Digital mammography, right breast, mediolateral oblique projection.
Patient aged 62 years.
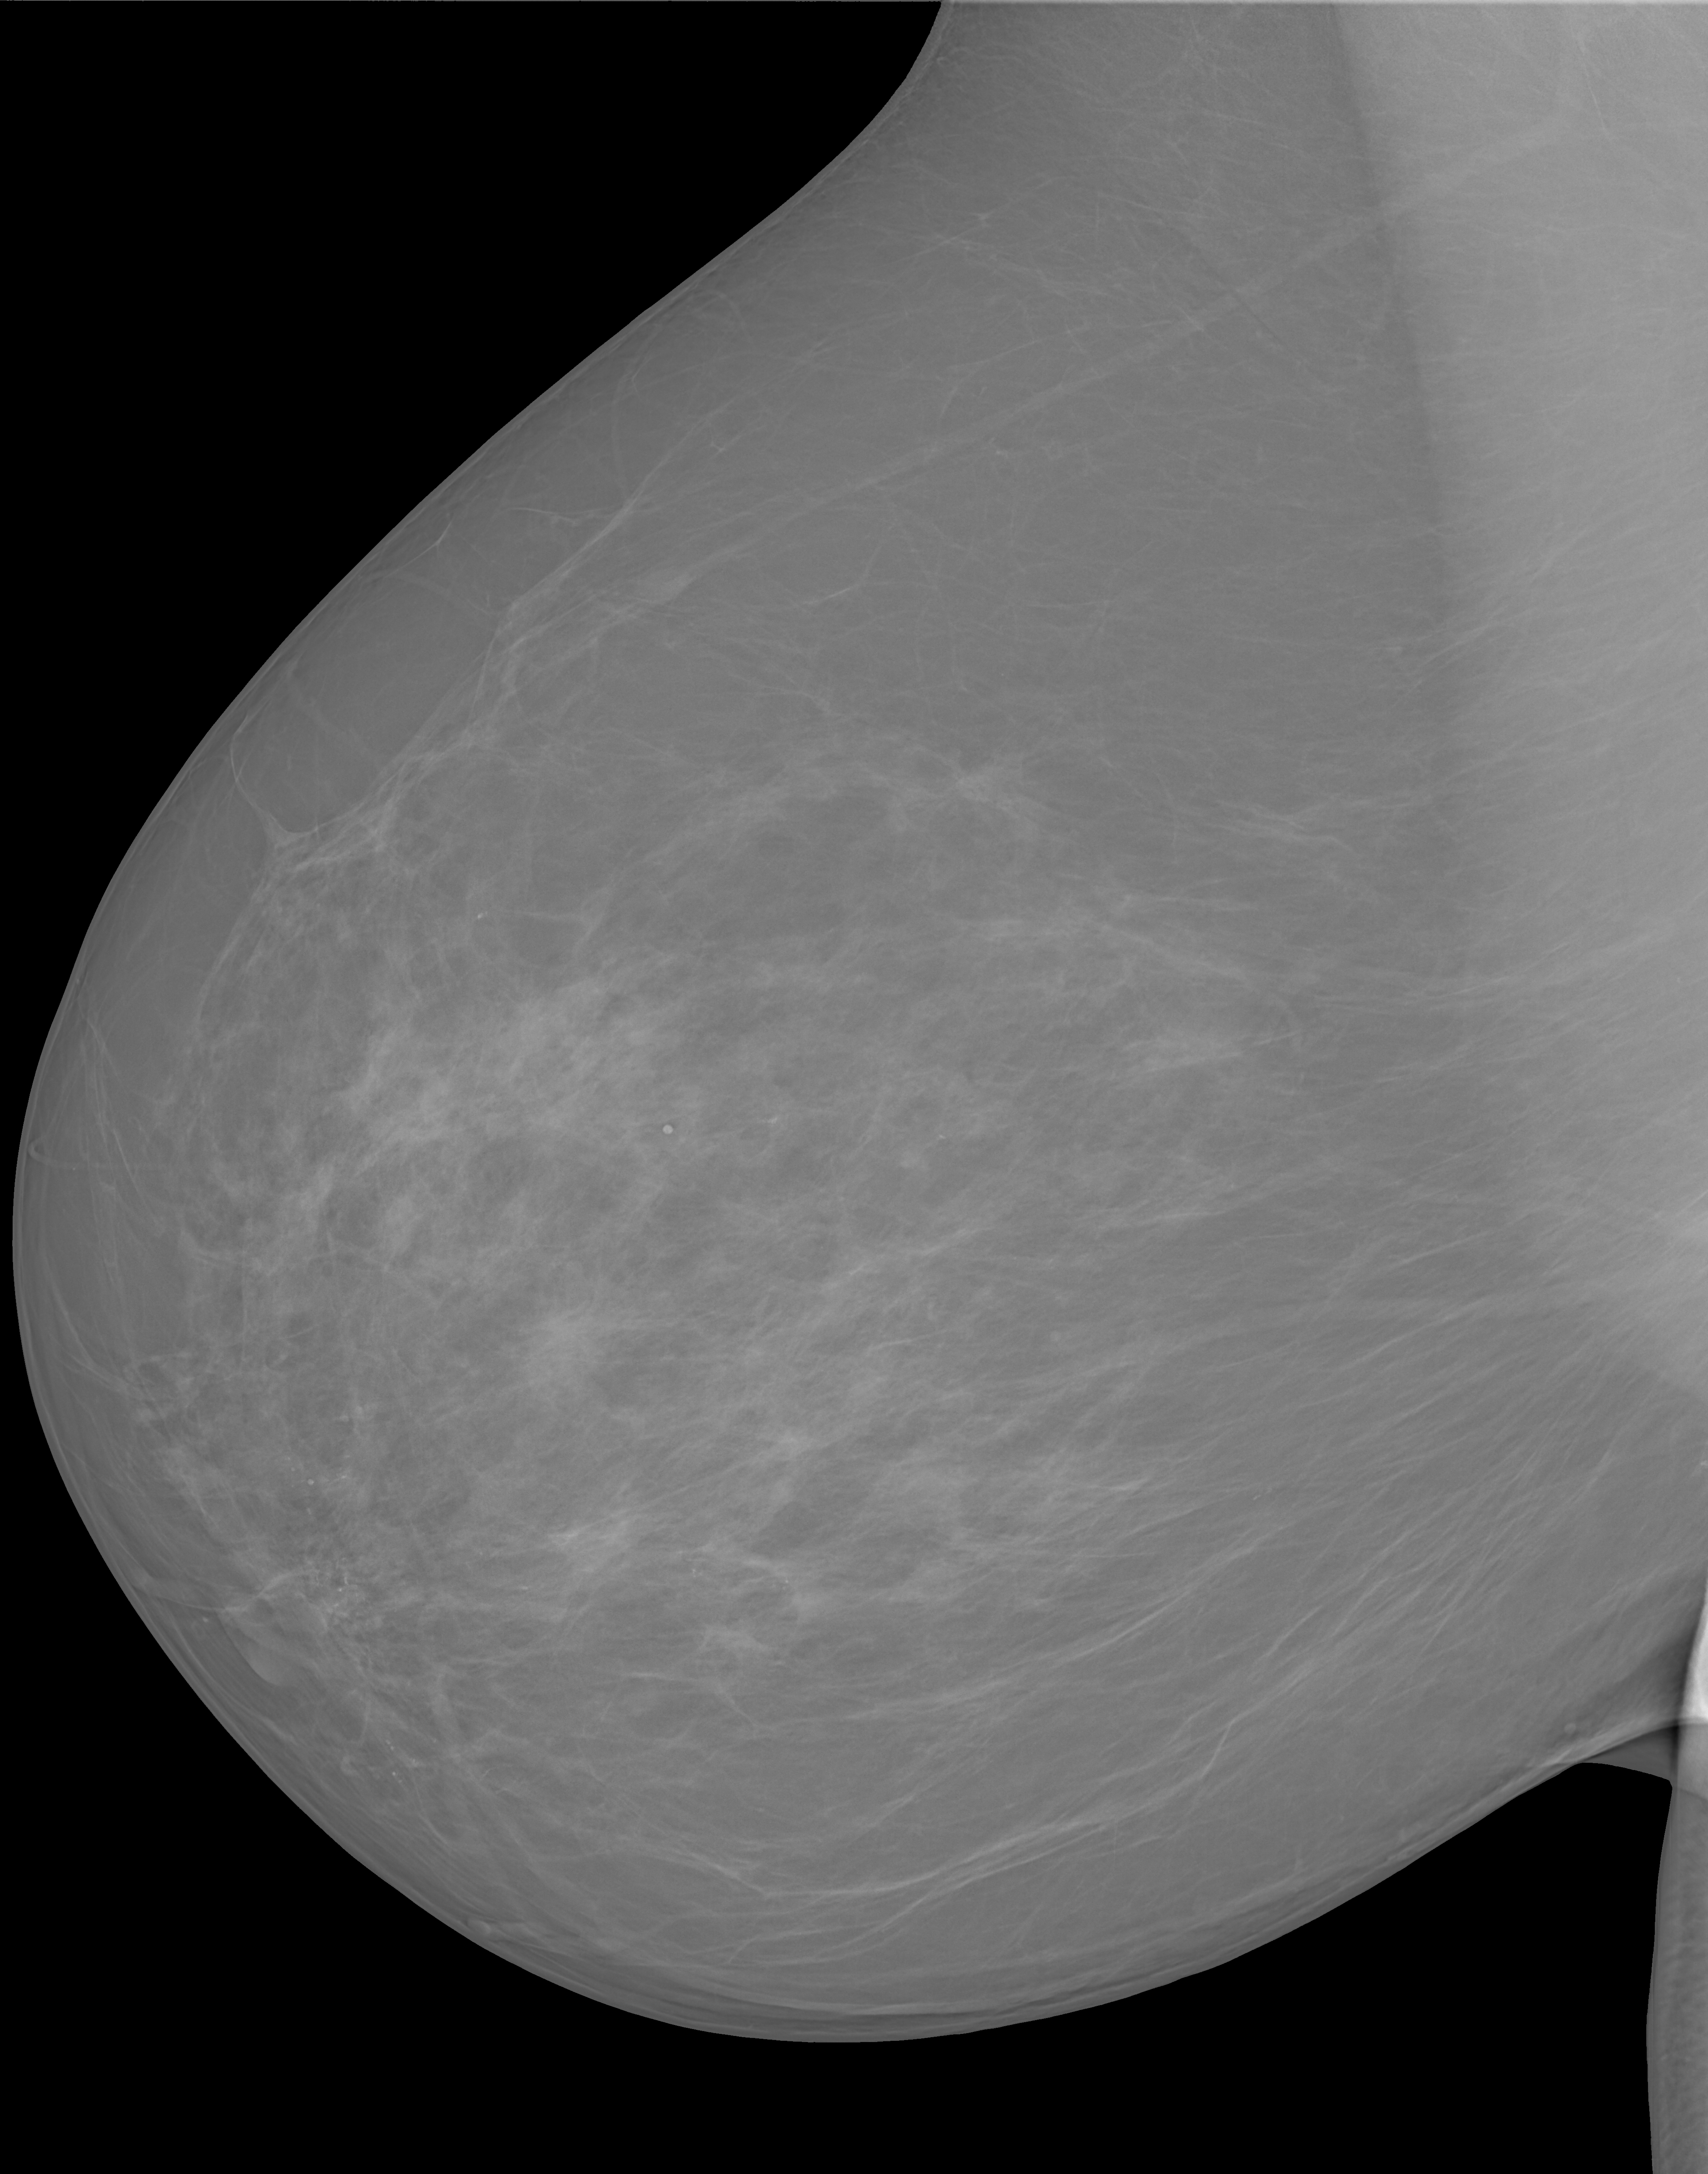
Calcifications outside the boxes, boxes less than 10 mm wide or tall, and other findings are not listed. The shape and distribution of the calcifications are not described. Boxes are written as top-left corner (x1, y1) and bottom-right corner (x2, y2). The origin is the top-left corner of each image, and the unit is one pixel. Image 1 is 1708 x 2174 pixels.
{"image": 1, "finding": "microcalcifications", "boxes": [{"x1": 250, "y1": 1439, "x2": 420, "y2": 1784}]}
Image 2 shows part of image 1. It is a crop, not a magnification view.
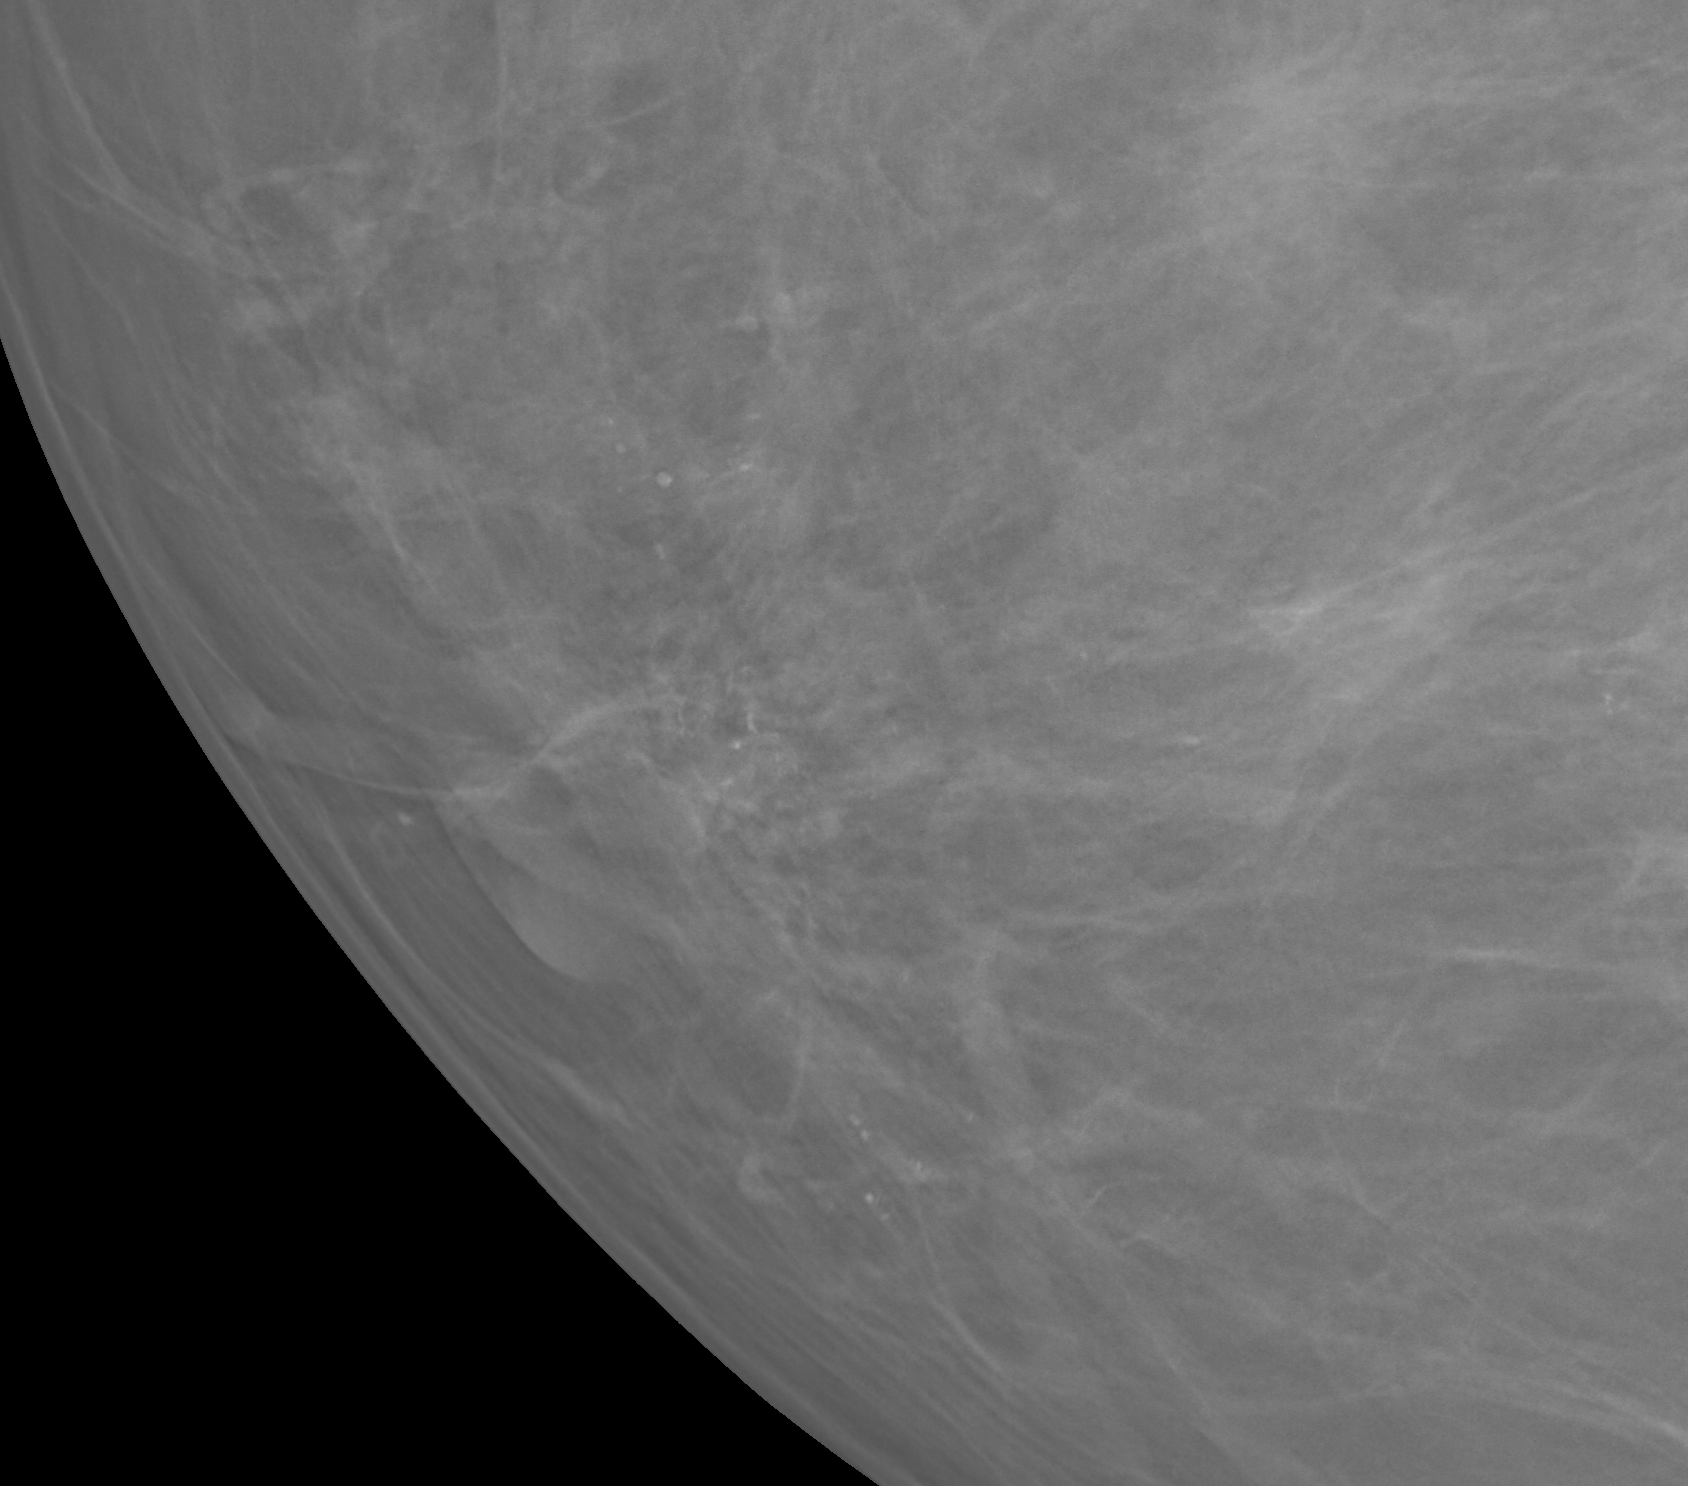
{"image": 2, "finding": "microcalcifications", "boxes": [{"x1": 516, "y1": 374, "x2": 933, "y2": 1224}]}